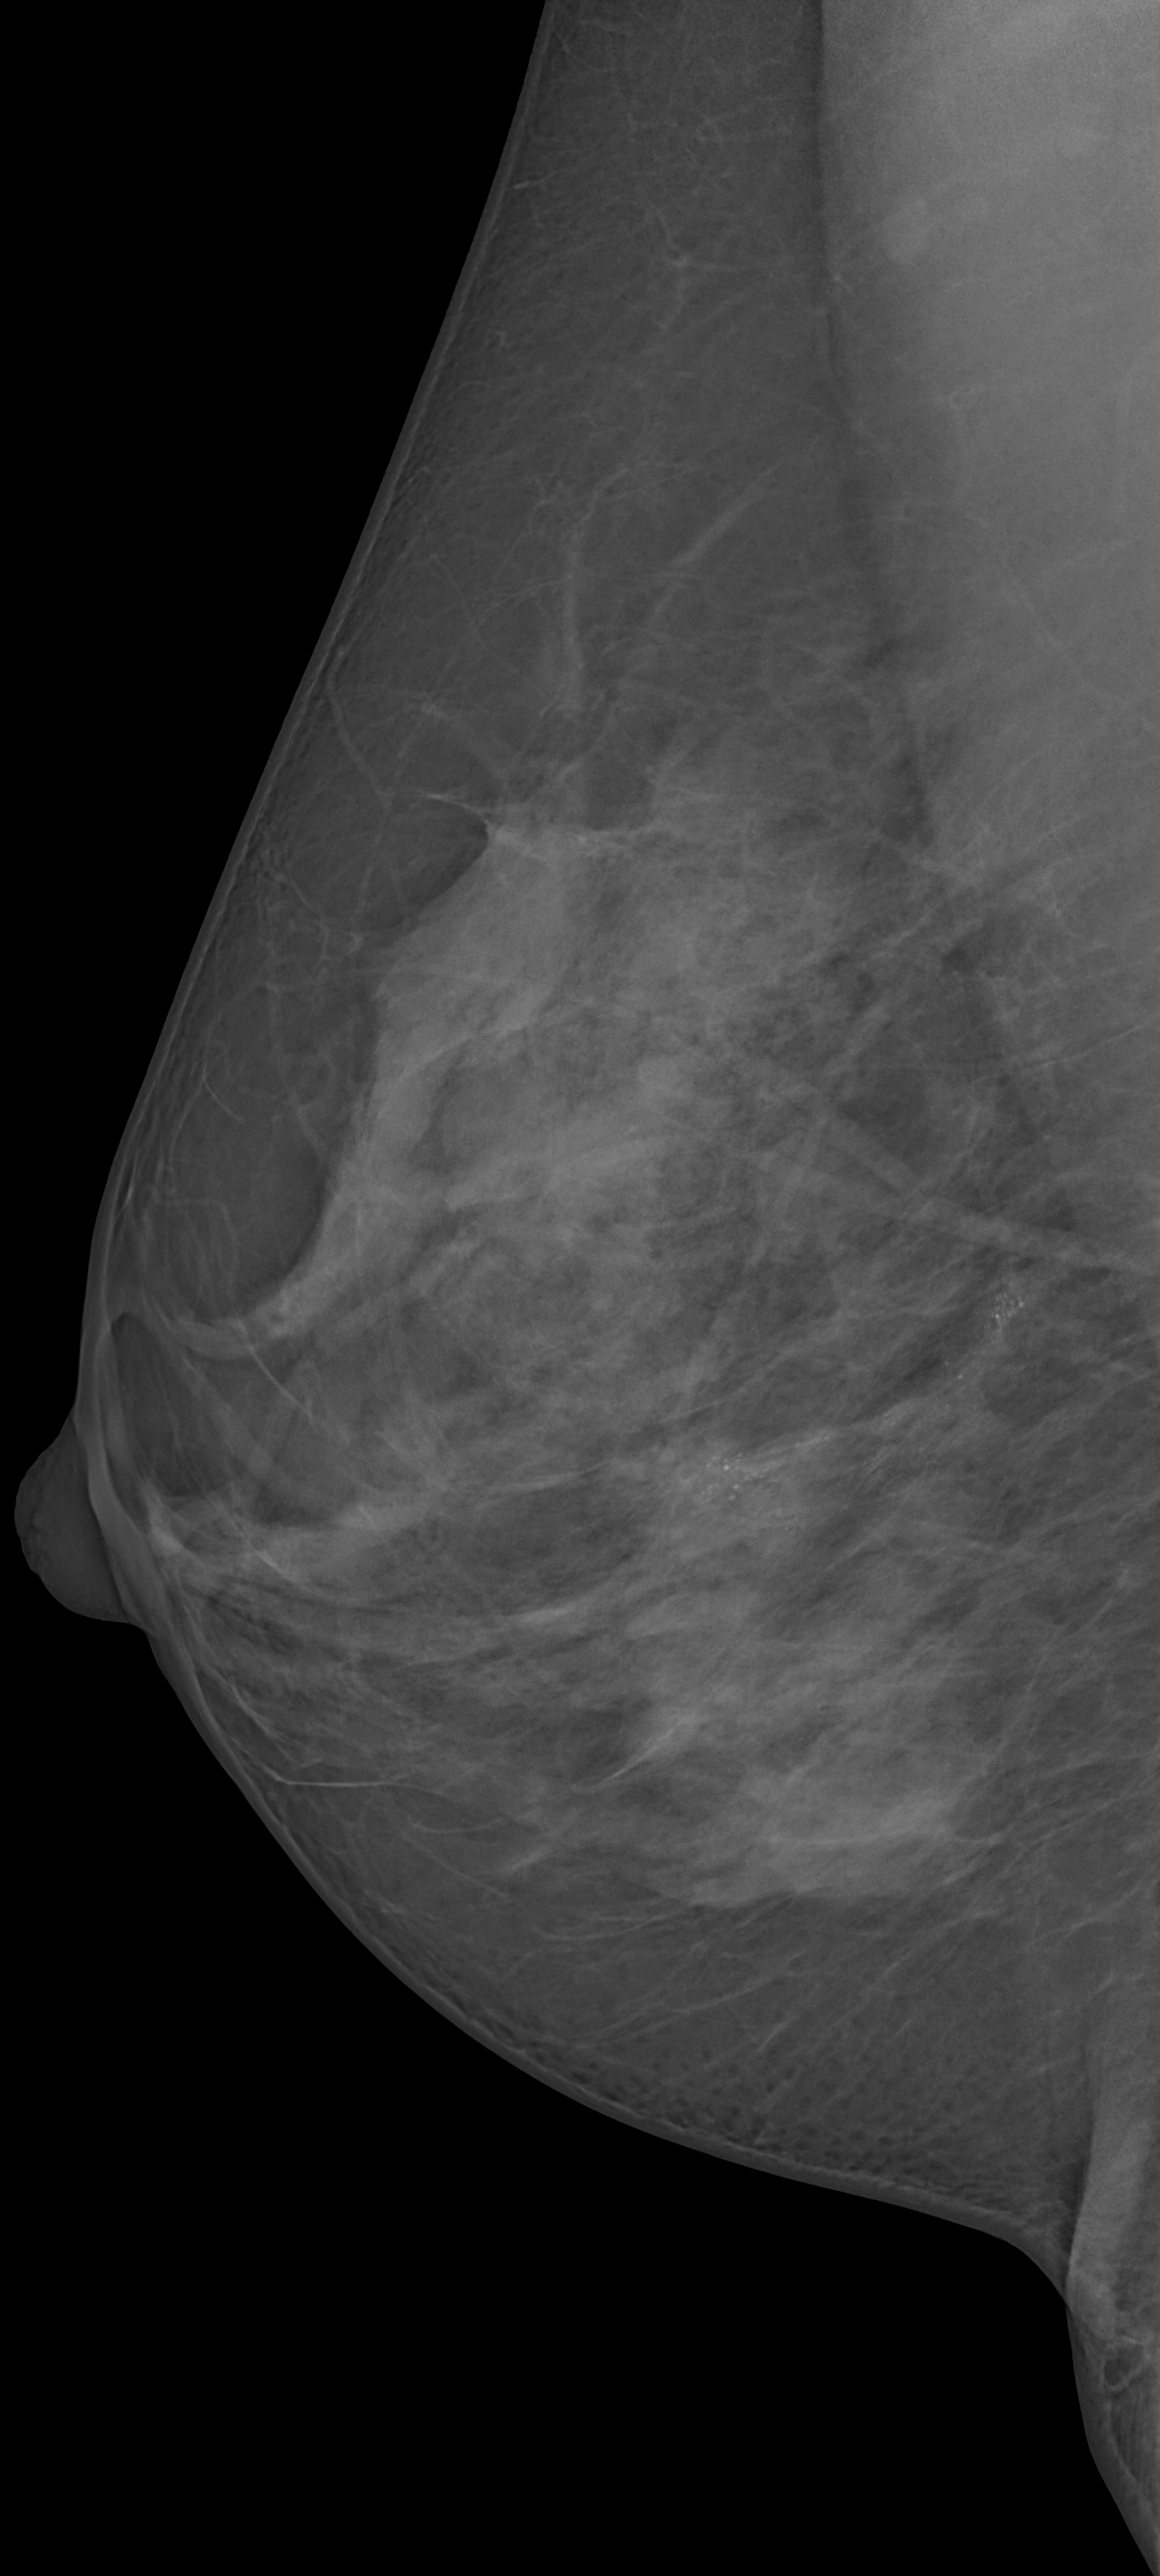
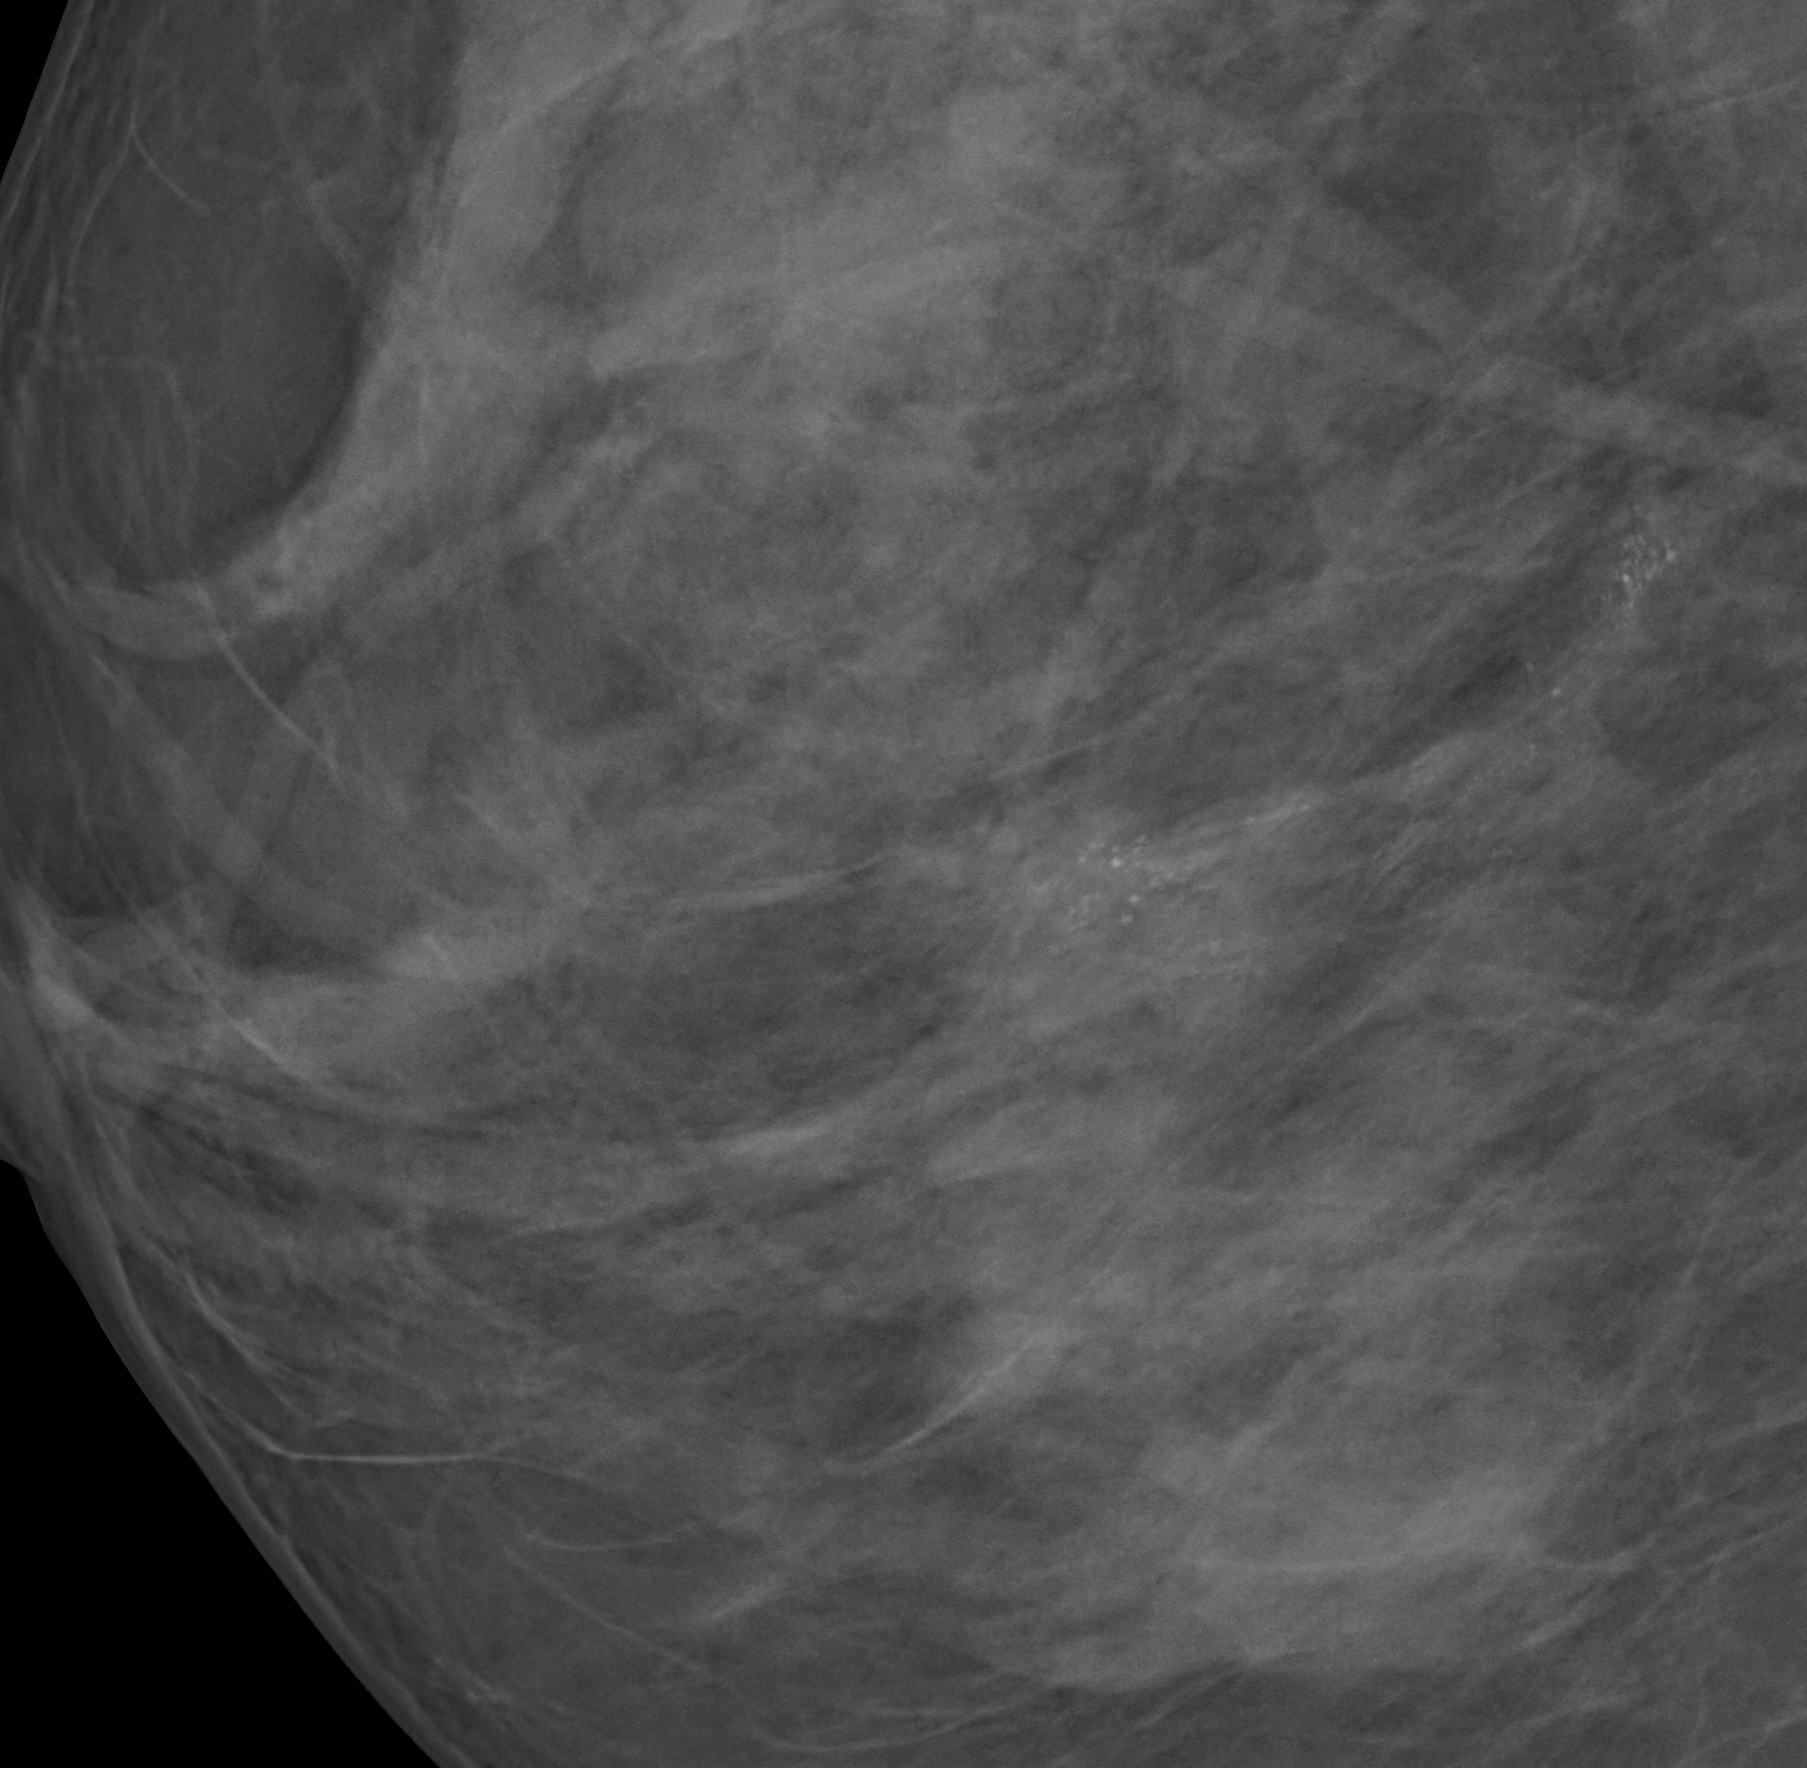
Right mediolateral oblique (MLO) mammogram.
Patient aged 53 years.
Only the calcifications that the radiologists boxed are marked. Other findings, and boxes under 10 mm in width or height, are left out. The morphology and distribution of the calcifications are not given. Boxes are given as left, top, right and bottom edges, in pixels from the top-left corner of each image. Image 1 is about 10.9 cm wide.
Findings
The radiologists marked calcifications in image 1: (left=591, top=1259, right=1058, bottom=1549).
Size of the box: about 44 x 27 mm (width x height).
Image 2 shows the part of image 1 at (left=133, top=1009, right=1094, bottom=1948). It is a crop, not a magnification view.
The marked calcifications lie within (left=862, top=470, right=1740, bottom=1017) in image 2.